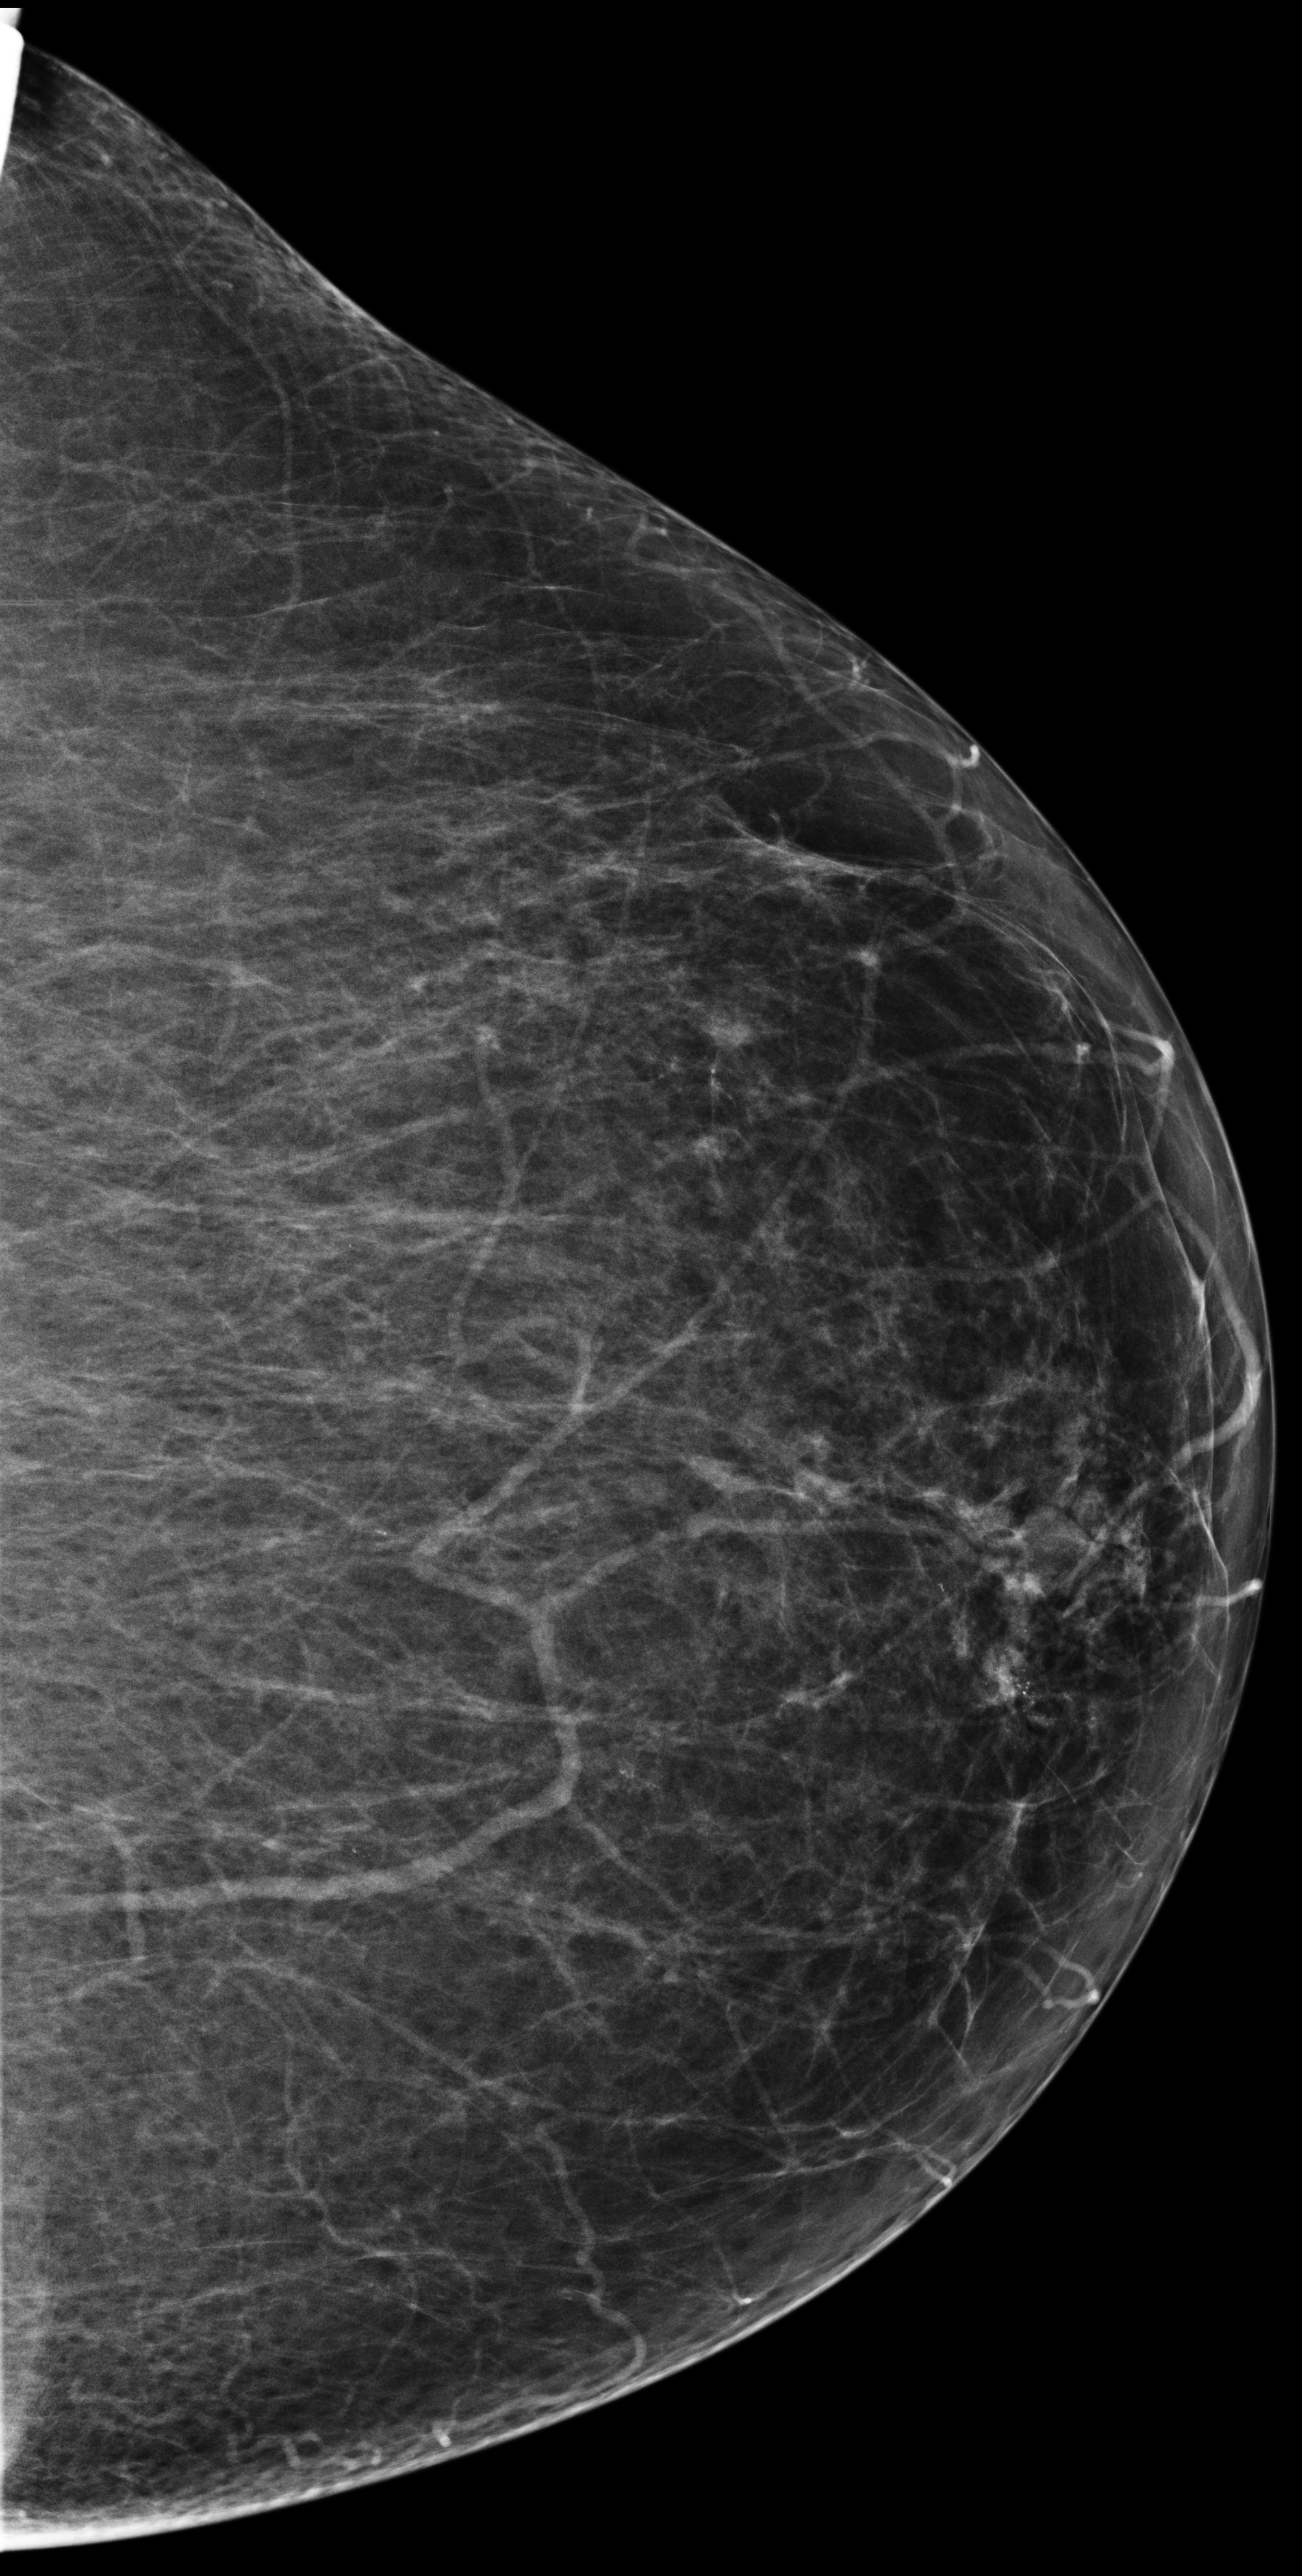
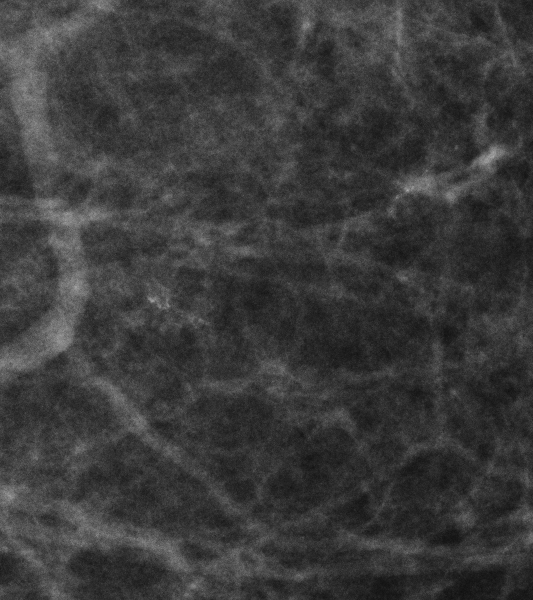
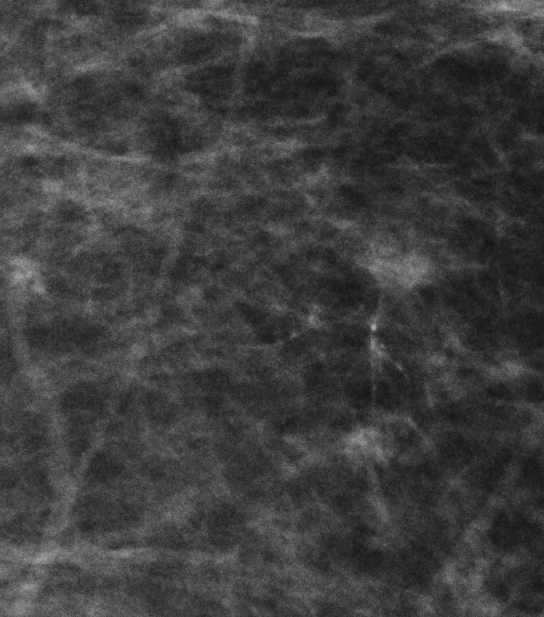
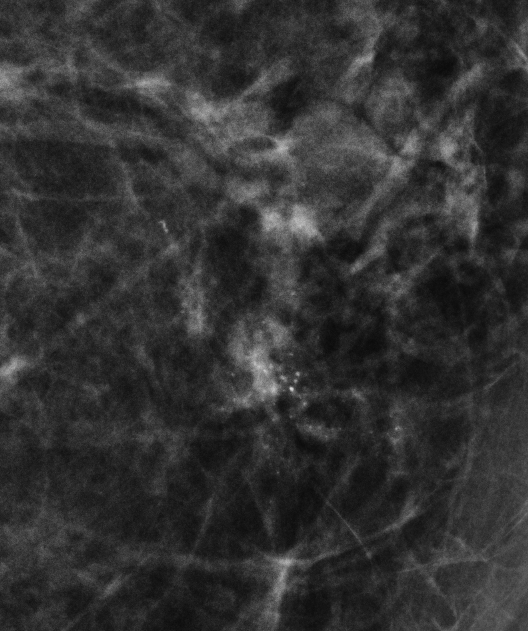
This is the CC view of the left breast.
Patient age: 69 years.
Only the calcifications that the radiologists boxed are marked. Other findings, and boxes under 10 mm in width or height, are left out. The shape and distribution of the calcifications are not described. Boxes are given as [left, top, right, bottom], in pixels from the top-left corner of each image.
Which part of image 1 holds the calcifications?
Marked in image 1: microcalcifications, at [583, 1723, 687, 1837], [632, 1016, 763, 1155] and [951, 1558, 1115, 1785].
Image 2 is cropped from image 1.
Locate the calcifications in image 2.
Within this crop (image 2) the box around the marked calcifications lies at [92, 225, 252, 400].
Image 2 contains the first of the boxes listed for image 1.
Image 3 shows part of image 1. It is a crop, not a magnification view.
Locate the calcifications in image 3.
The marked calcifications lie within [249, 242, 450, 457] in image 3.
Image 3 contains the second of the boxes listed for image 1.
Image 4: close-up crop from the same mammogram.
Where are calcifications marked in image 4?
The marked calcifications lie within [178, 181, 431, 531] in image 4.
Image 4 contains the third of the boxes listed for image 1.